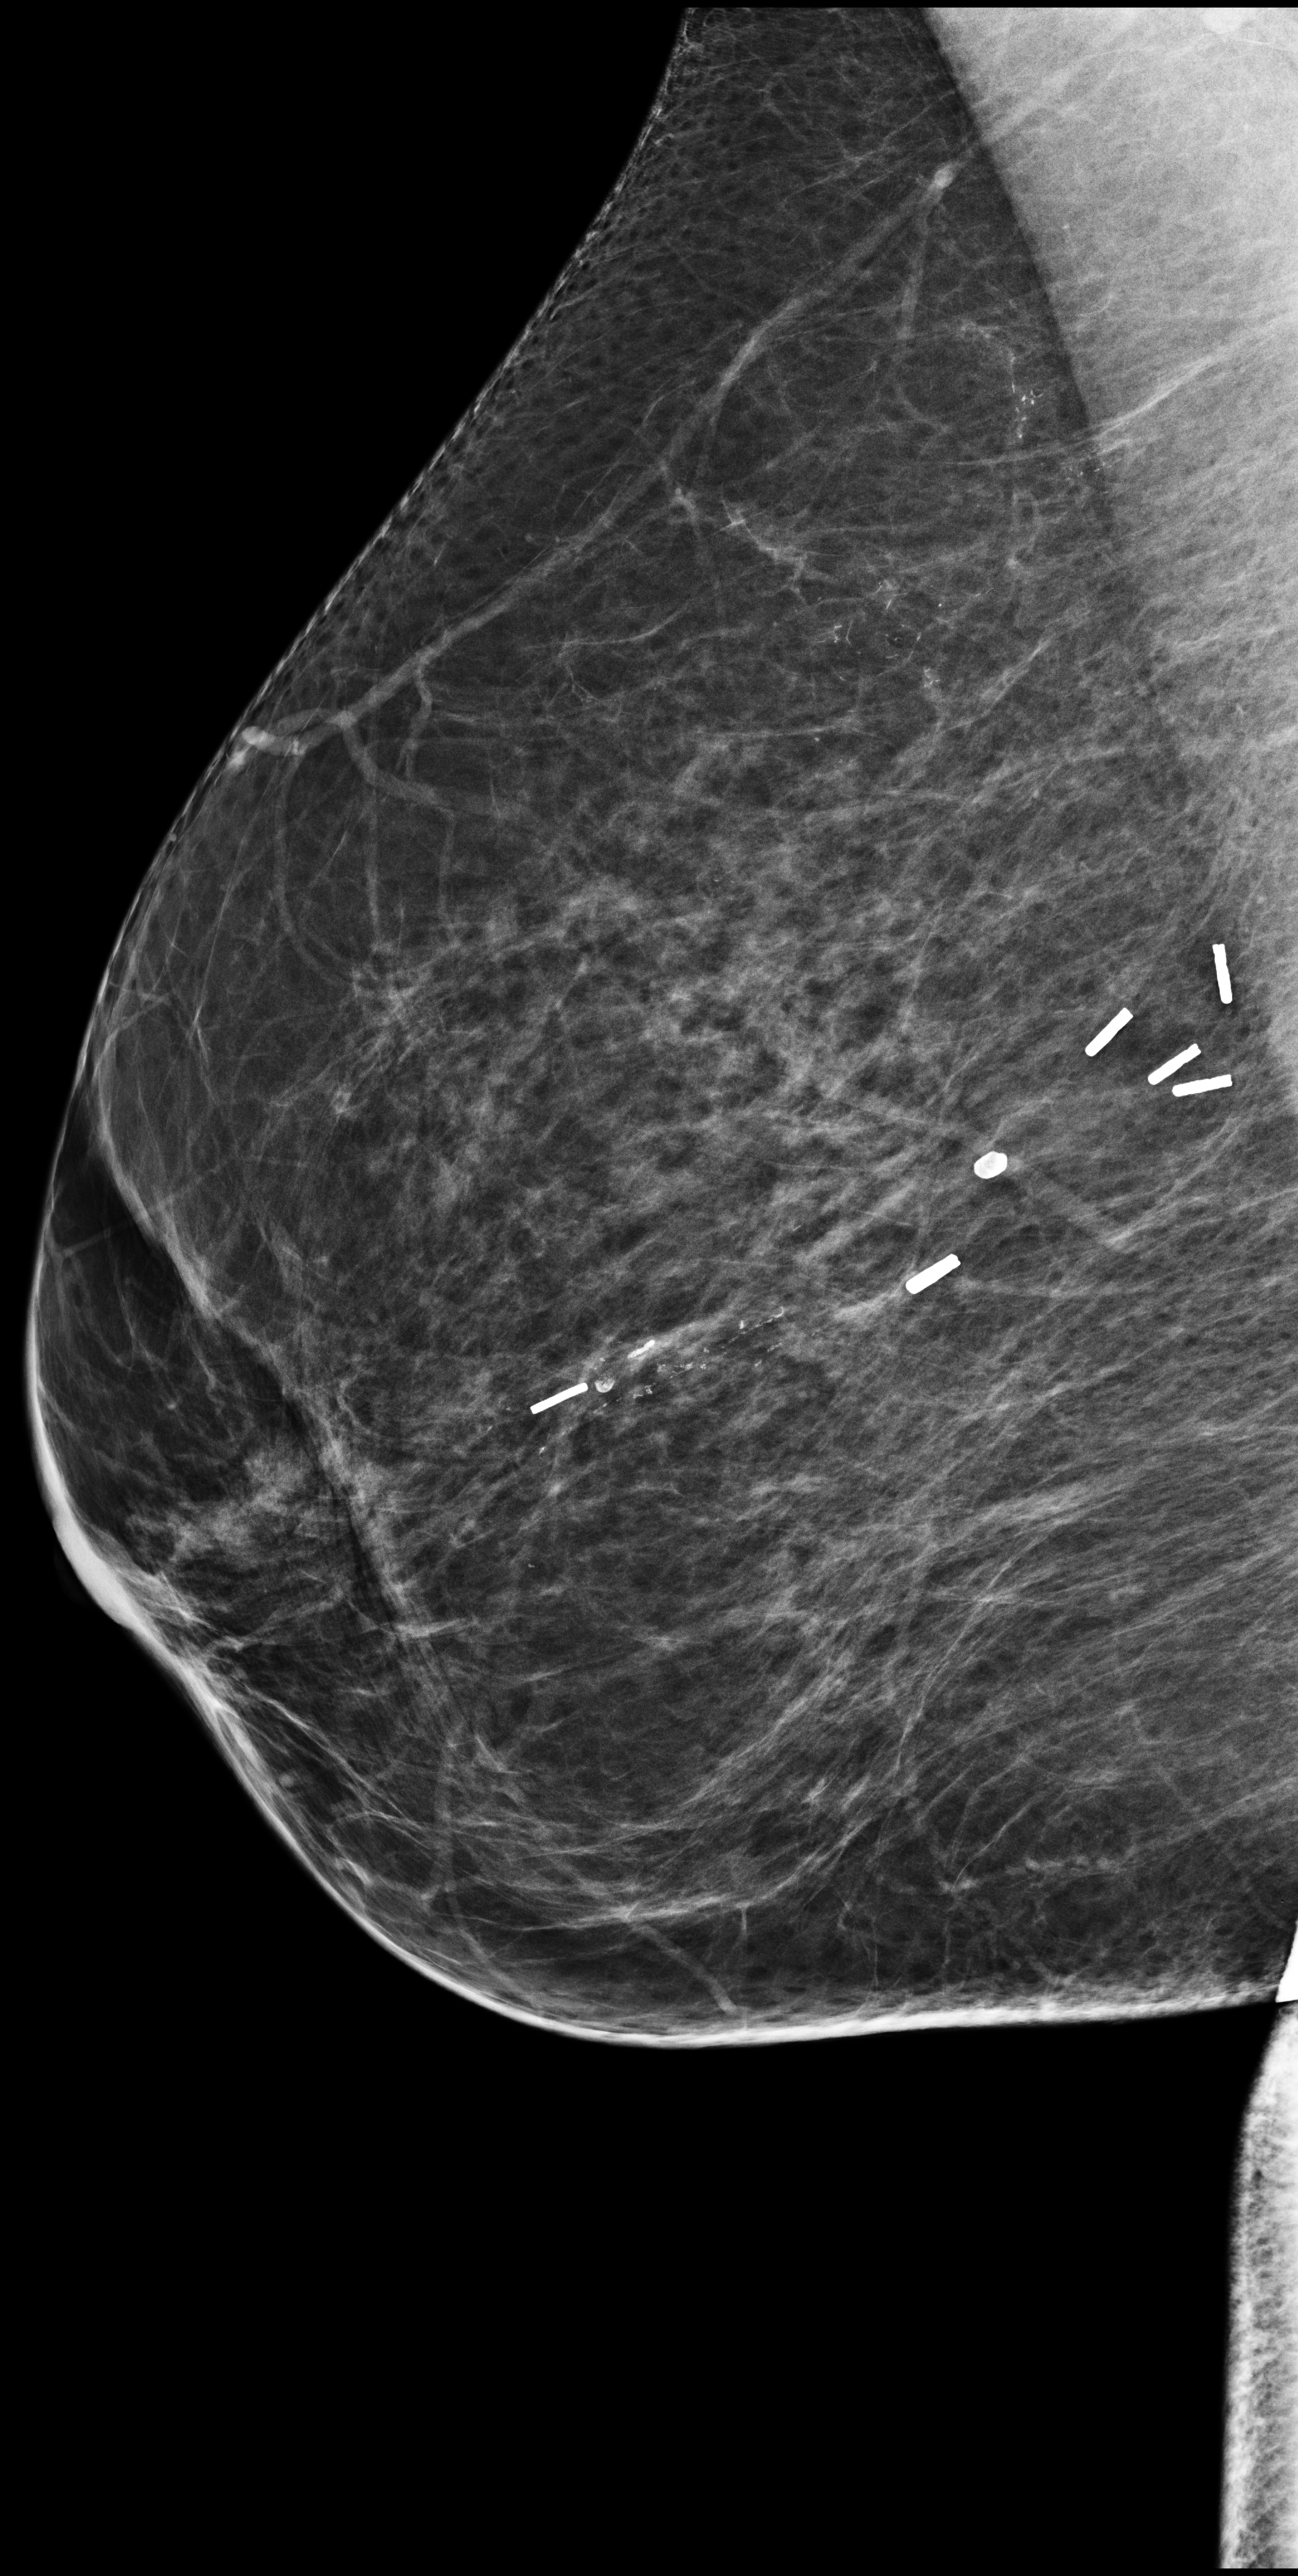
Right mediolateral oblique mammogram.
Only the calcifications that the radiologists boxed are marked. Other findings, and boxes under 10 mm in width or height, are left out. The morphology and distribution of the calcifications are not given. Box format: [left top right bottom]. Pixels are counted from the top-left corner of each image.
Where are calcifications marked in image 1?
Marked in image 1: calcifications, at [513 1288 846 1415] and [986 343 1128 512].
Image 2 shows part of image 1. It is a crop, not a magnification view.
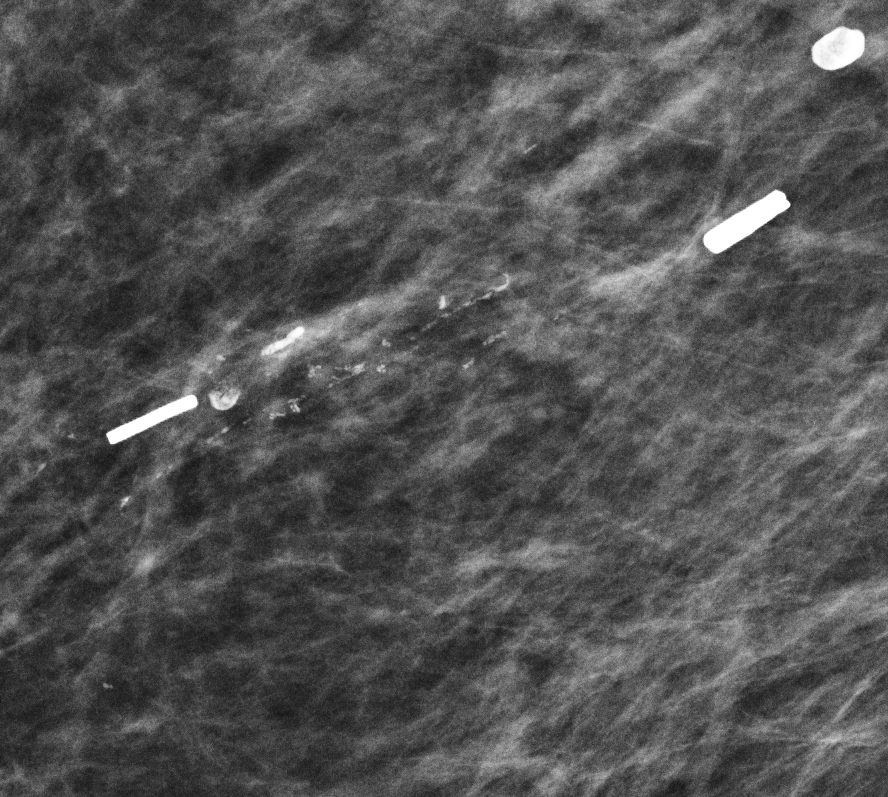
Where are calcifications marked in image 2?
The marked calcifications lie within [78 244 608 446] in image 2.
Image 2 contains the first of the boxes listed for image 1.
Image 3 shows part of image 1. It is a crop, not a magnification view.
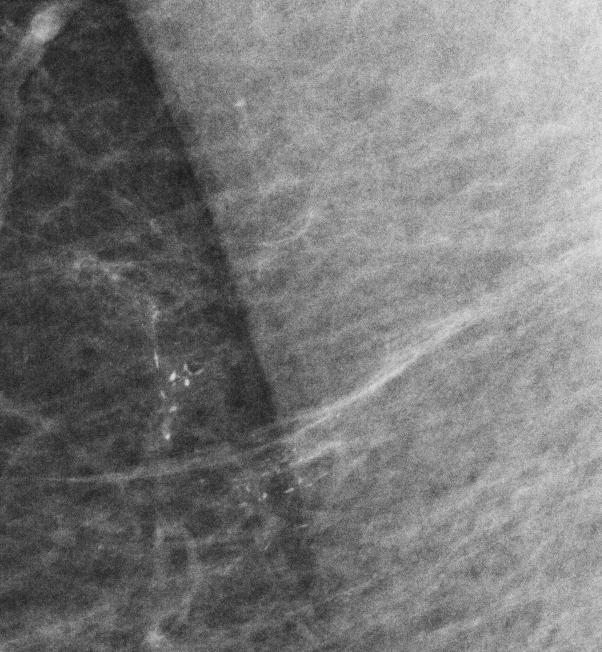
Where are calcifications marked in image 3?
Within this crop (image 3) the box around the marked calcifications lies at [113 289 338 557].
Image 3 contains the second of the boxes listed for image 1.